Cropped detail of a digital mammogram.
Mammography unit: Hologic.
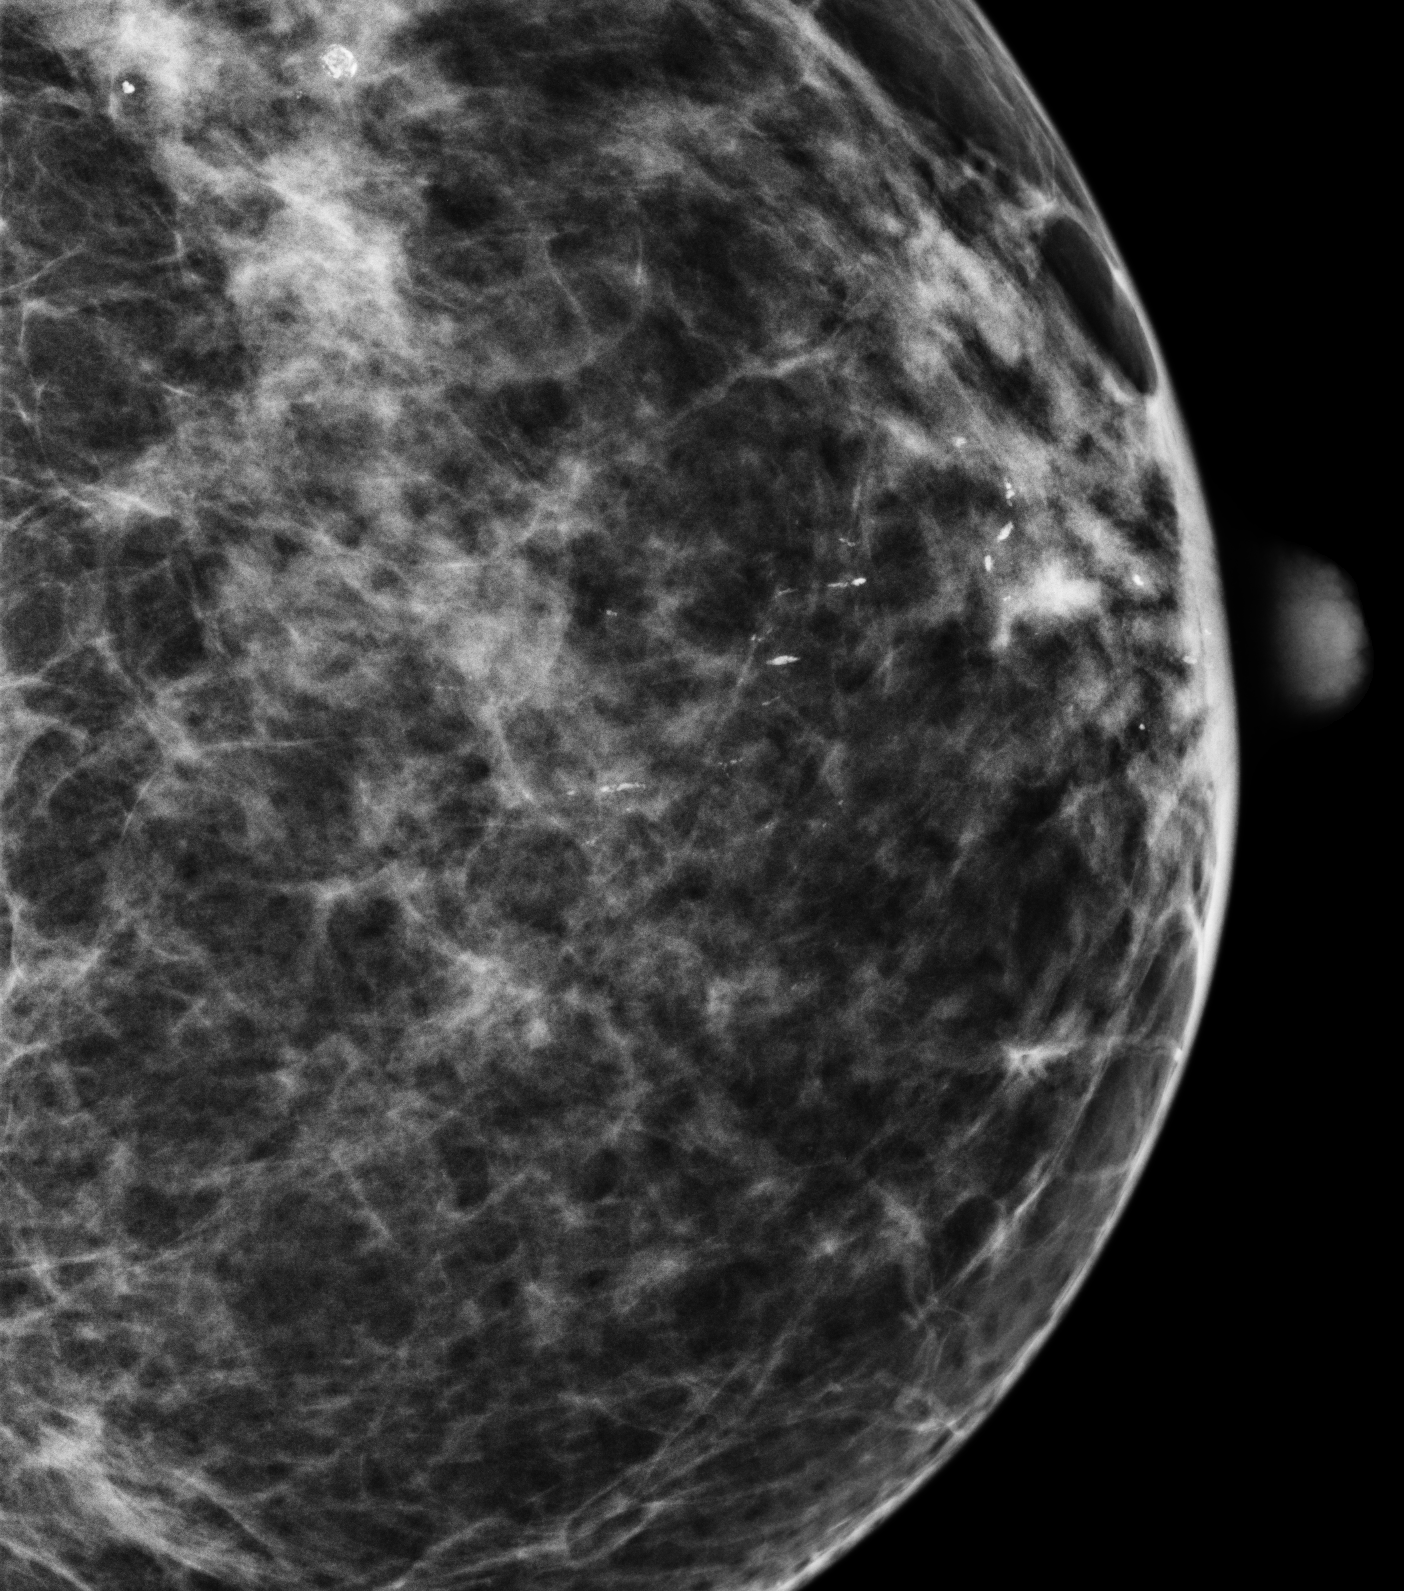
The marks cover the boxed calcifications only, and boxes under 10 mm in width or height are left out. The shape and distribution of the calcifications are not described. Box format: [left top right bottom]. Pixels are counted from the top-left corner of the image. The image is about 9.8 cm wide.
Calcifications are marked (one box): [495 436 1065 836].
The box measures about 40 x 28 mm (width x height).